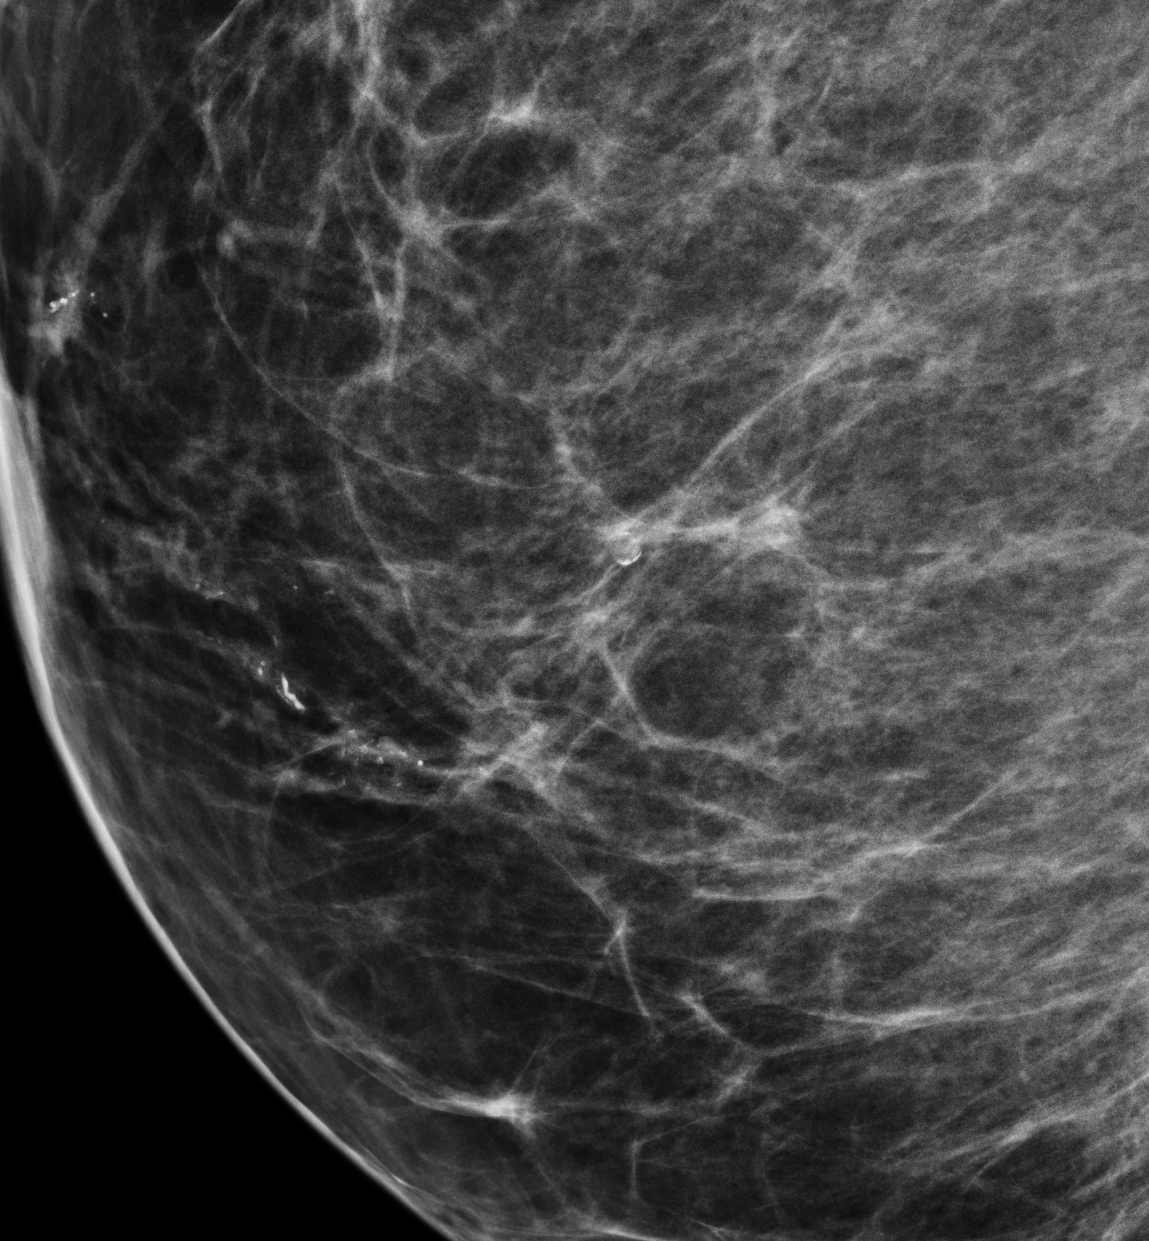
This image is cropped from a mammogram.
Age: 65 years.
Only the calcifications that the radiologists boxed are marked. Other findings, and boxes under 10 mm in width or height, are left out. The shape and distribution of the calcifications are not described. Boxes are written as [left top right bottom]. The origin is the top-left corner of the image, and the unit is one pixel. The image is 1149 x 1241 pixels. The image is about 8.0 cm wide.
Marked calcifications: [74 475 471 807]
Box size (width x height): about 28 x 23 mm